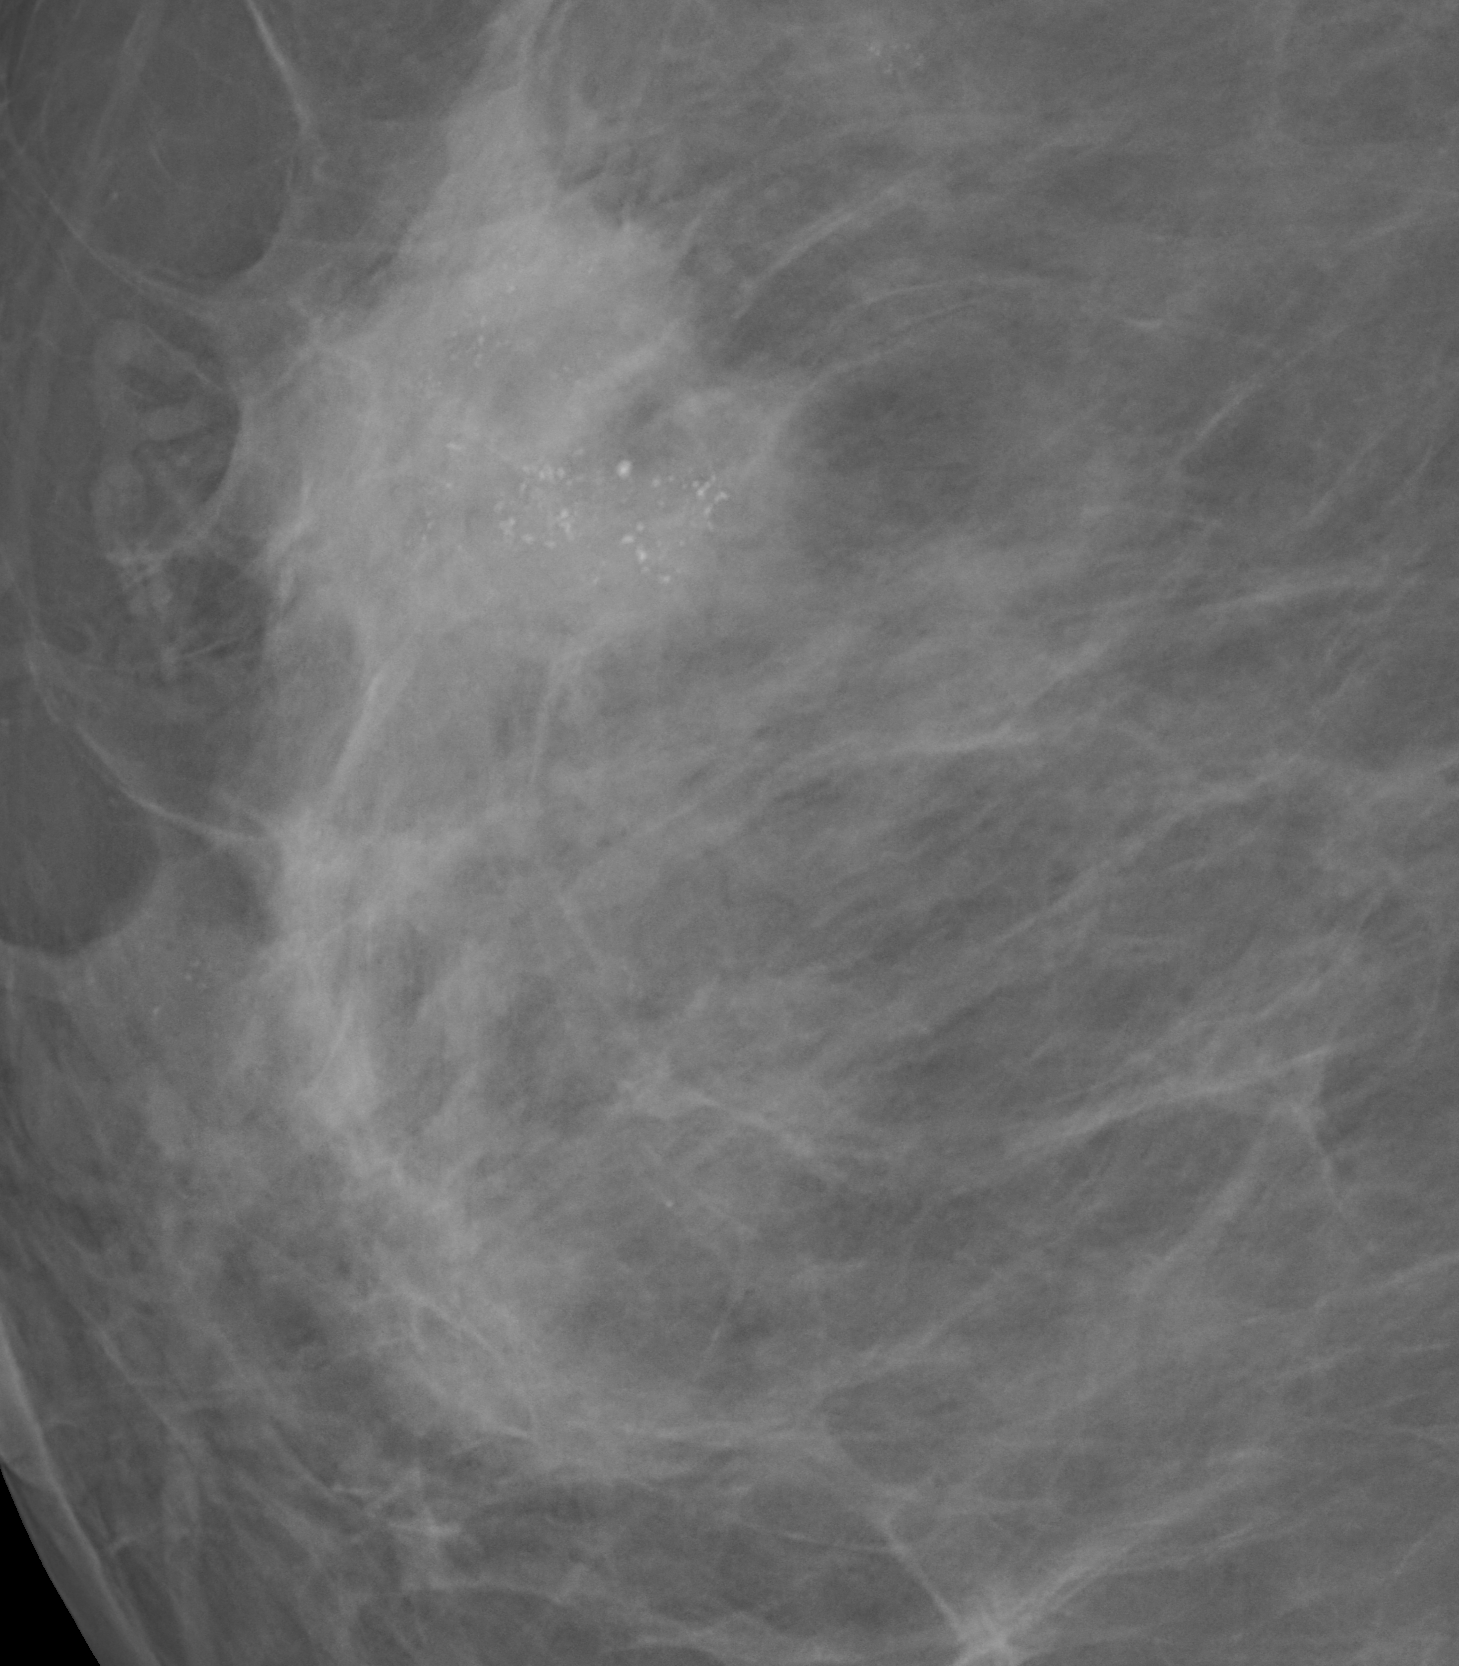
Cropped detail of a digital mammogram.
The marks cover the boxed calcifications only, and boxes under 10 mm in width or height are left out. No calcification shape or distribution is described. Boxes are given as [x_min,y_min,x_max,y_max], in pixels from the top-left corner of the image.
In the image, one box marks microcalcifications, at [244,71,774,661].